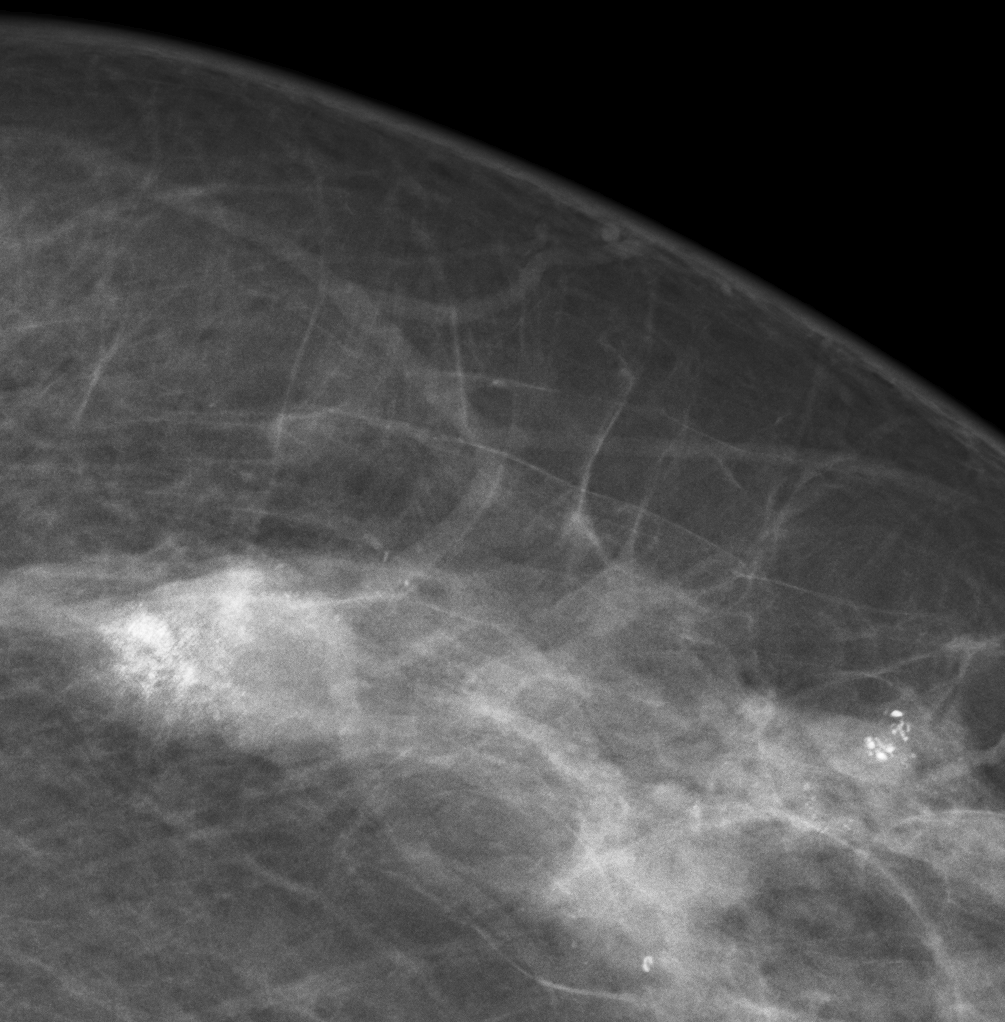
Close-up crop from a mammogram.
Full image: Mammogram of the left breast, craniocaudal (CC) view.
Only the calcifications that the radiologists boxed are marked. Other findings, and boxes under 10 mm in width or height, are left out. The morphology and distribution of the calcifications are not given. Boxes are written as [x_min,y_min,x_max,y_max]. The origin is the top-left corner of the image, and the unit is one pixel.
In the image, two boxes mark calcifications, at [90,553,370,769] and [778,686,934,833].